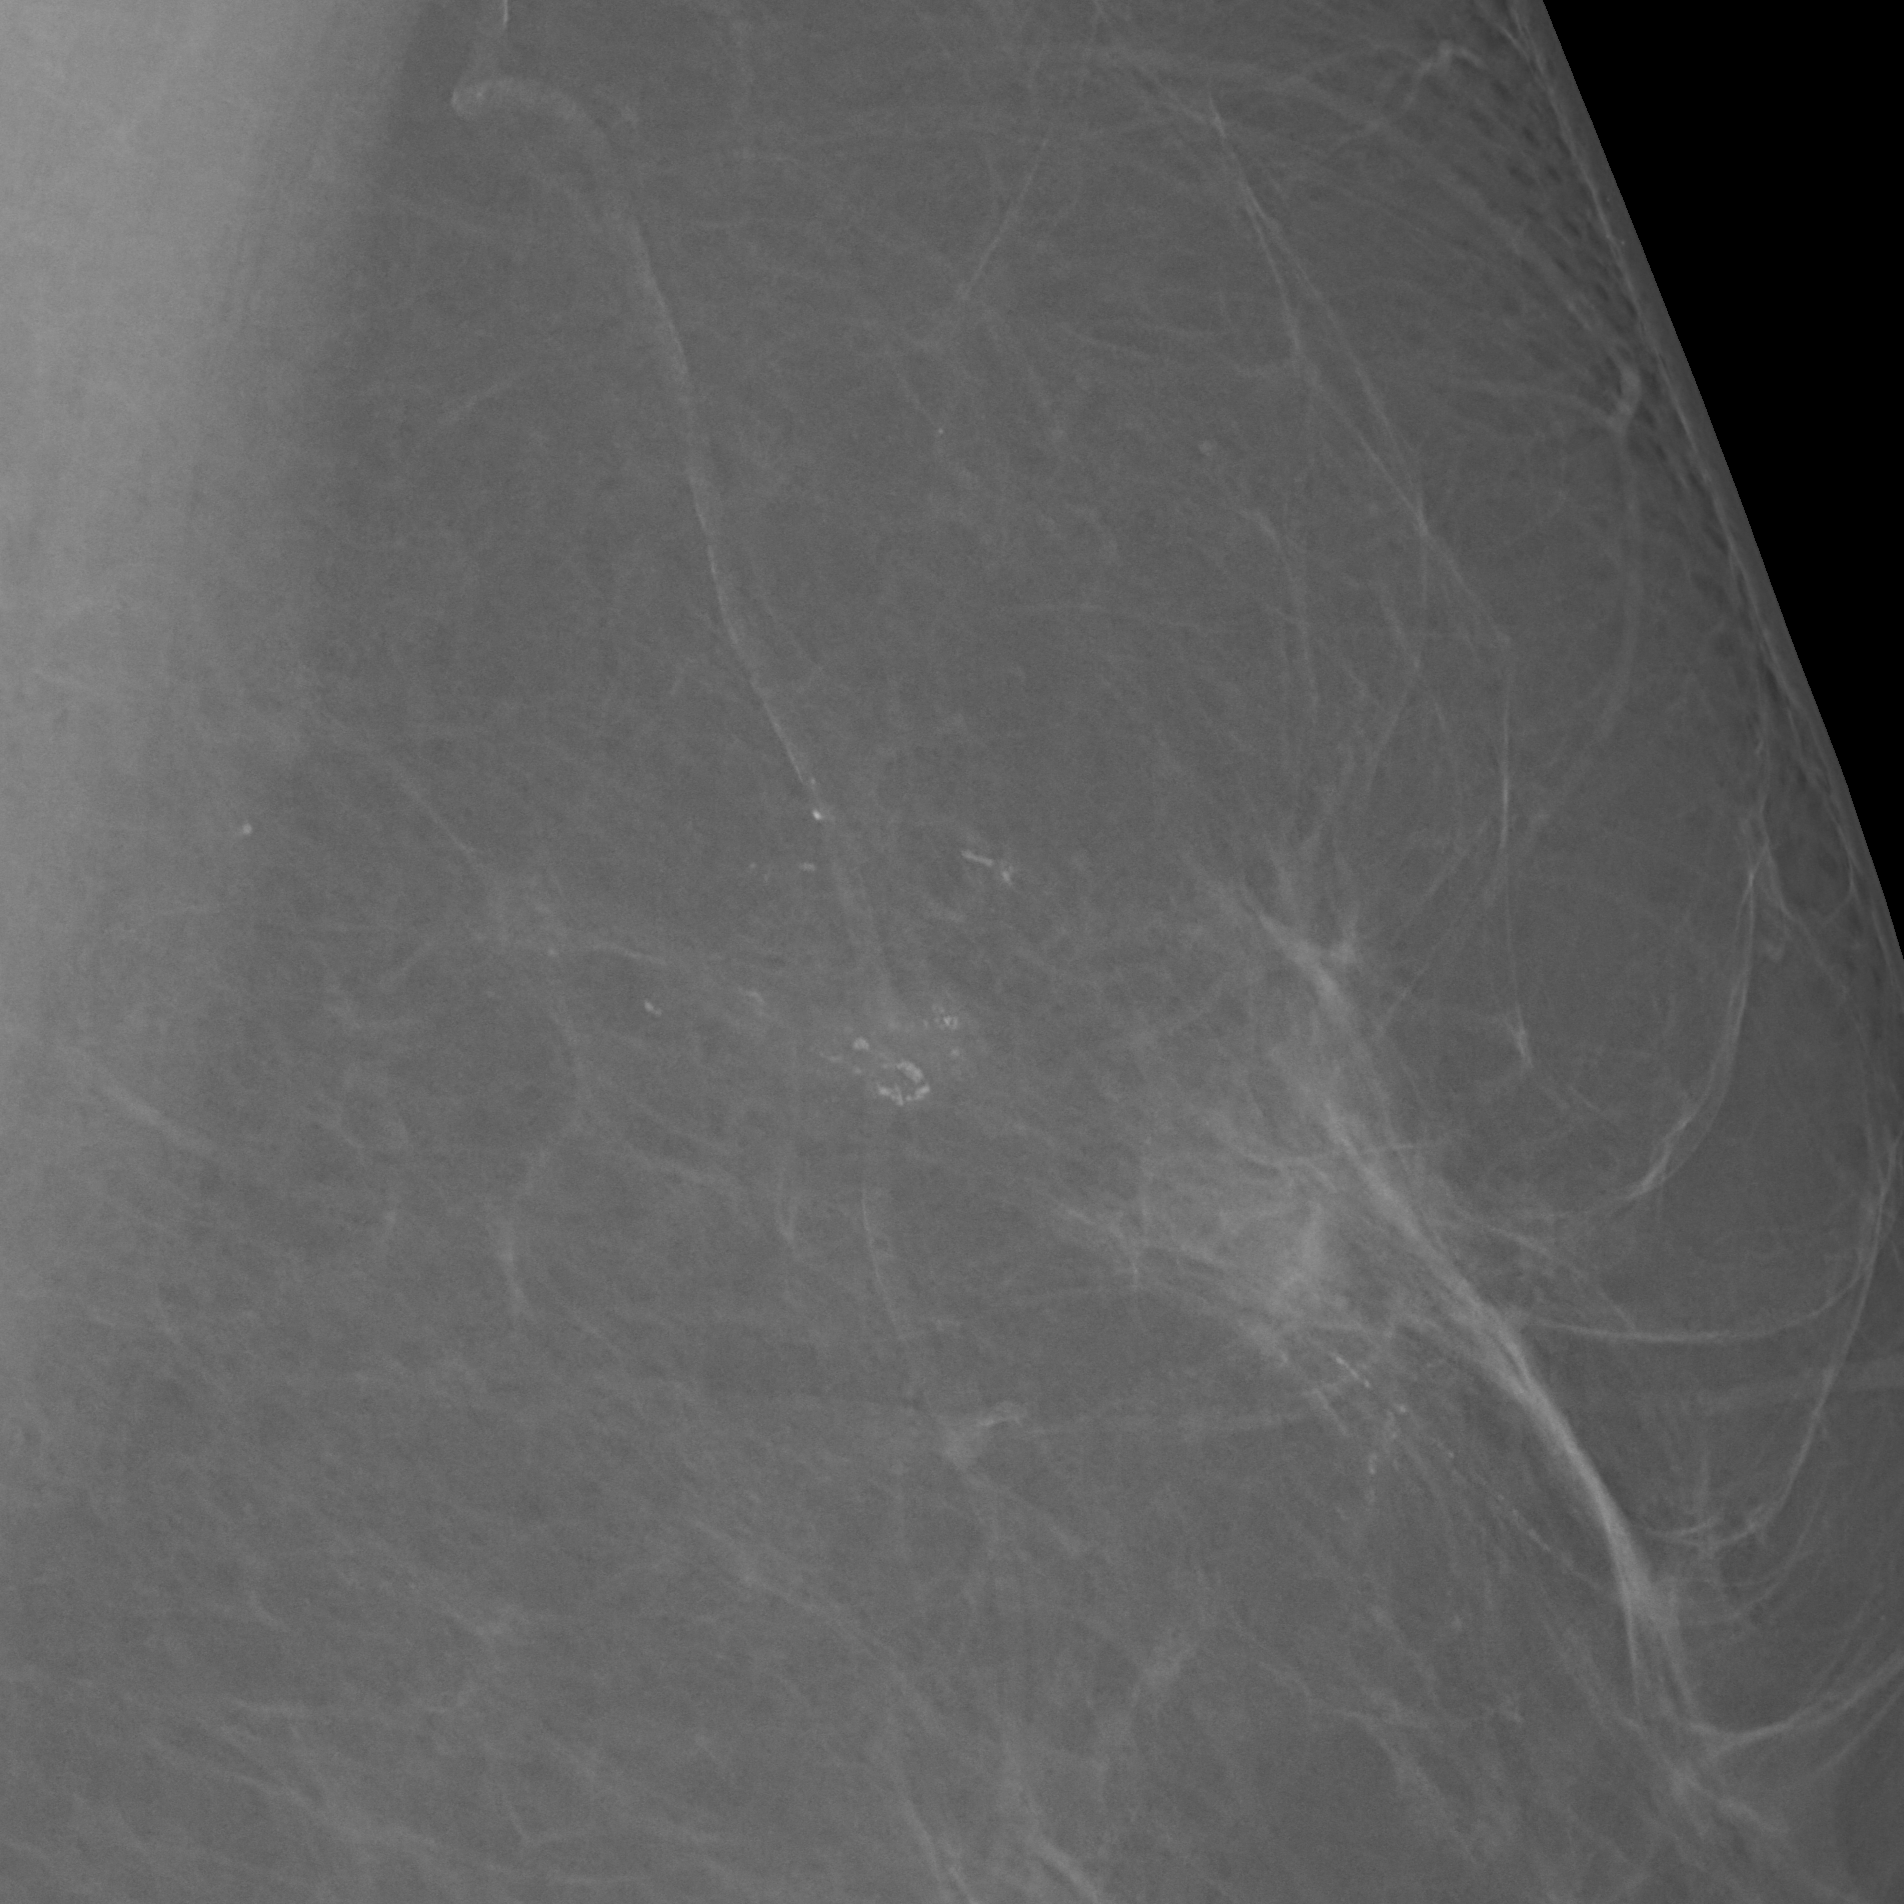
Cropped detail of a digital mammogram.
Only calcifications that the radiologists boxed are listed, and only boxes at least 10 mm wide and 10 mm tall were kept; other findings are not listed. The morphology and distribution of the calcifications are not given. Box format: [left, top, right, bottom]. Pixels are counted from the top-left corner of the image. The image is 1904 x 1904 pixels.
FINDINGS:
The radiologists marked microcalcifications: [501, 791, 1703, 1629].